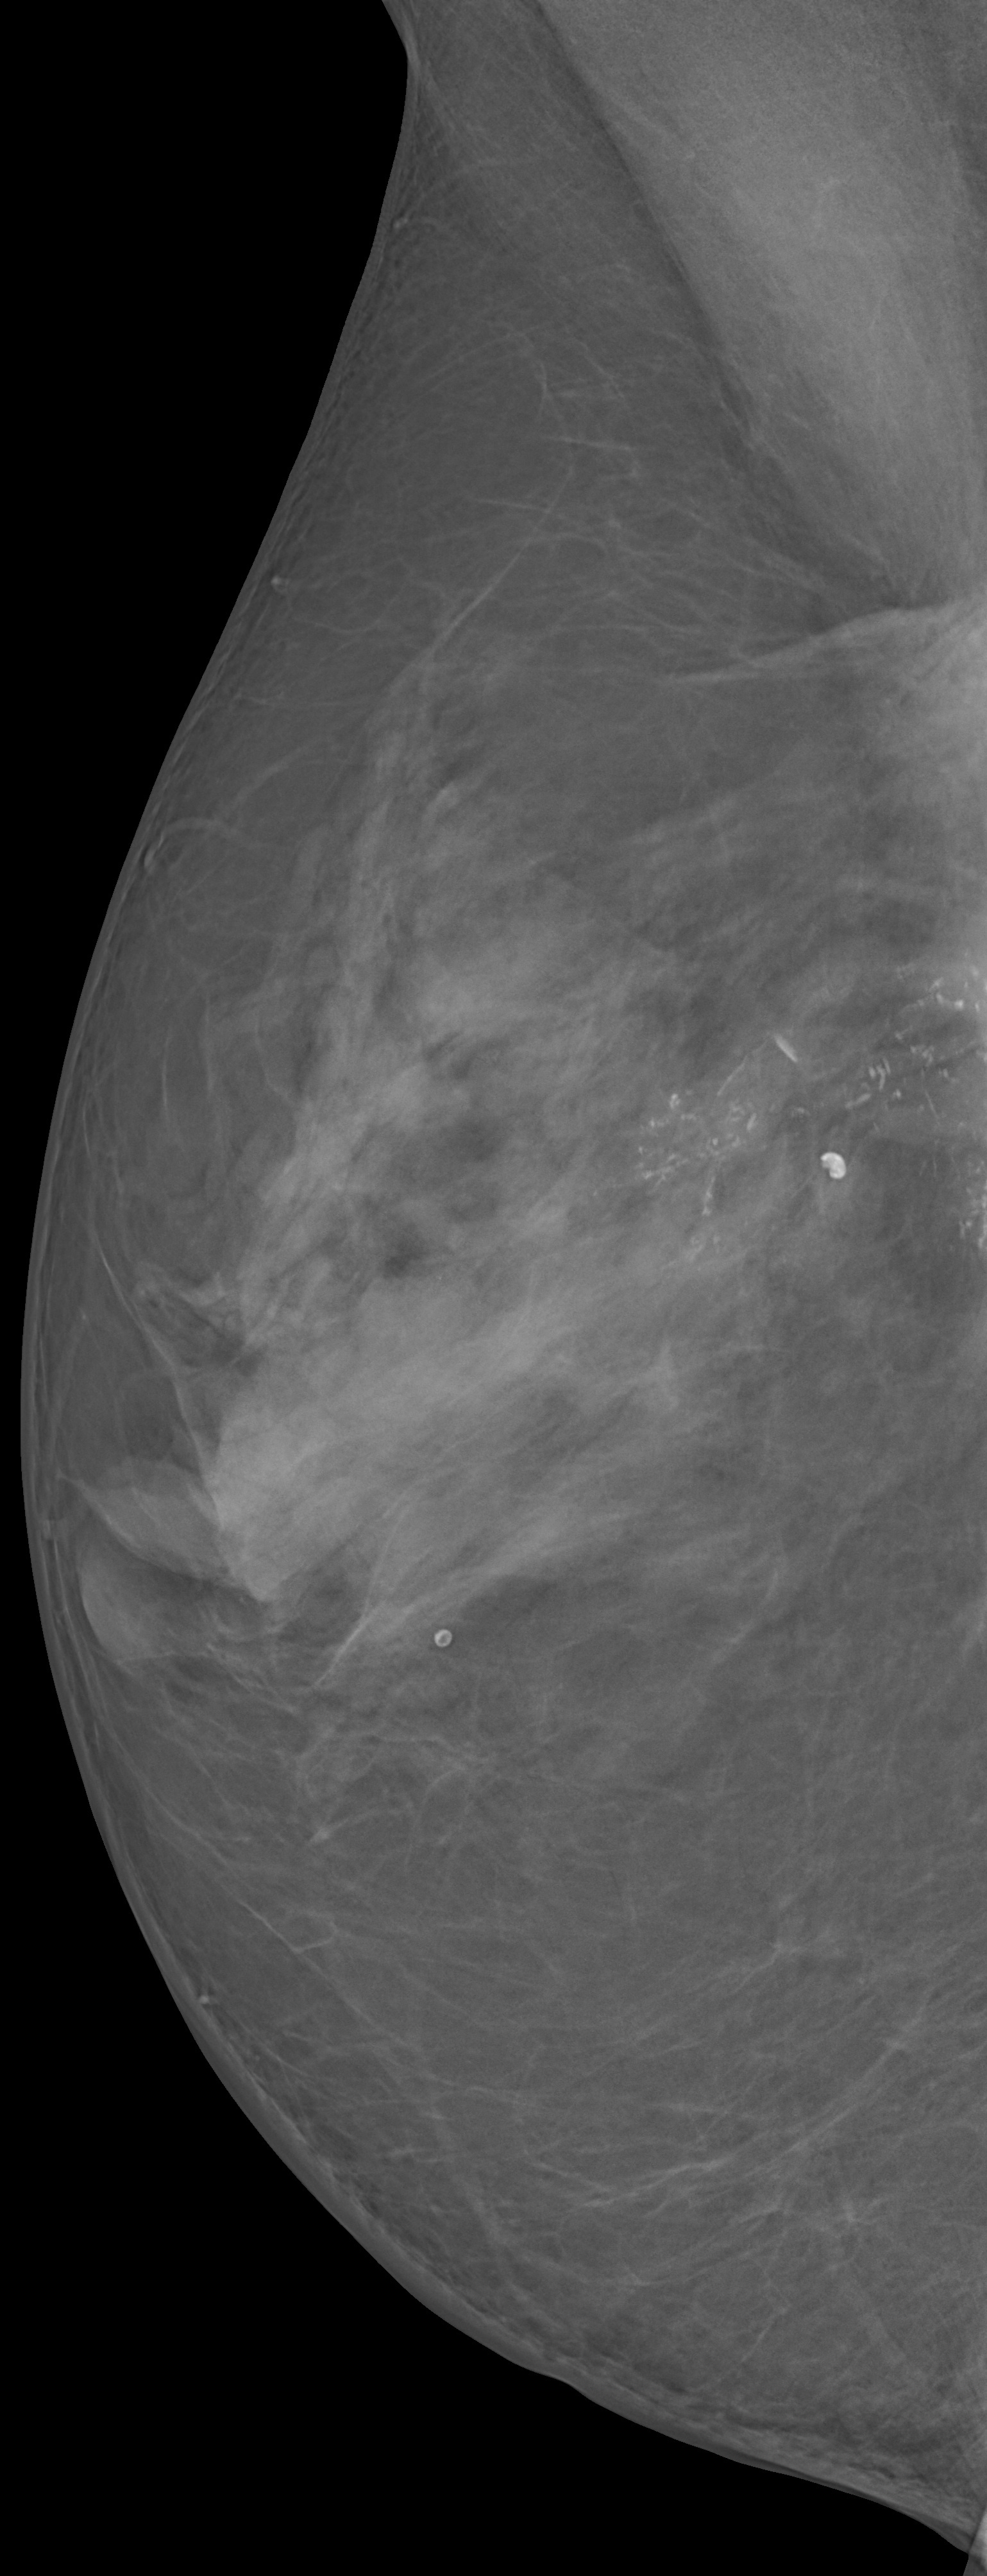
Mammogram of the right breast, mediolateral oblique view.
The image comes from a Philips system.
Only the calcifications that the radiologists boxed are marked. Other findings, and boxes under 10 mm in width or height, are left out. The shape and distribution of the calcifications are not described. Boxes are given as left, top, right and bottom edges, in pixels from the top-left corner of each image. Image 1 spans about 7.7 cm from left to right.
Marked microcalcifications in image 1: {"left": 609, "top": 951, "right": 987, "bottom": 1316}
Box size (width x height): about 30 x 28 mm
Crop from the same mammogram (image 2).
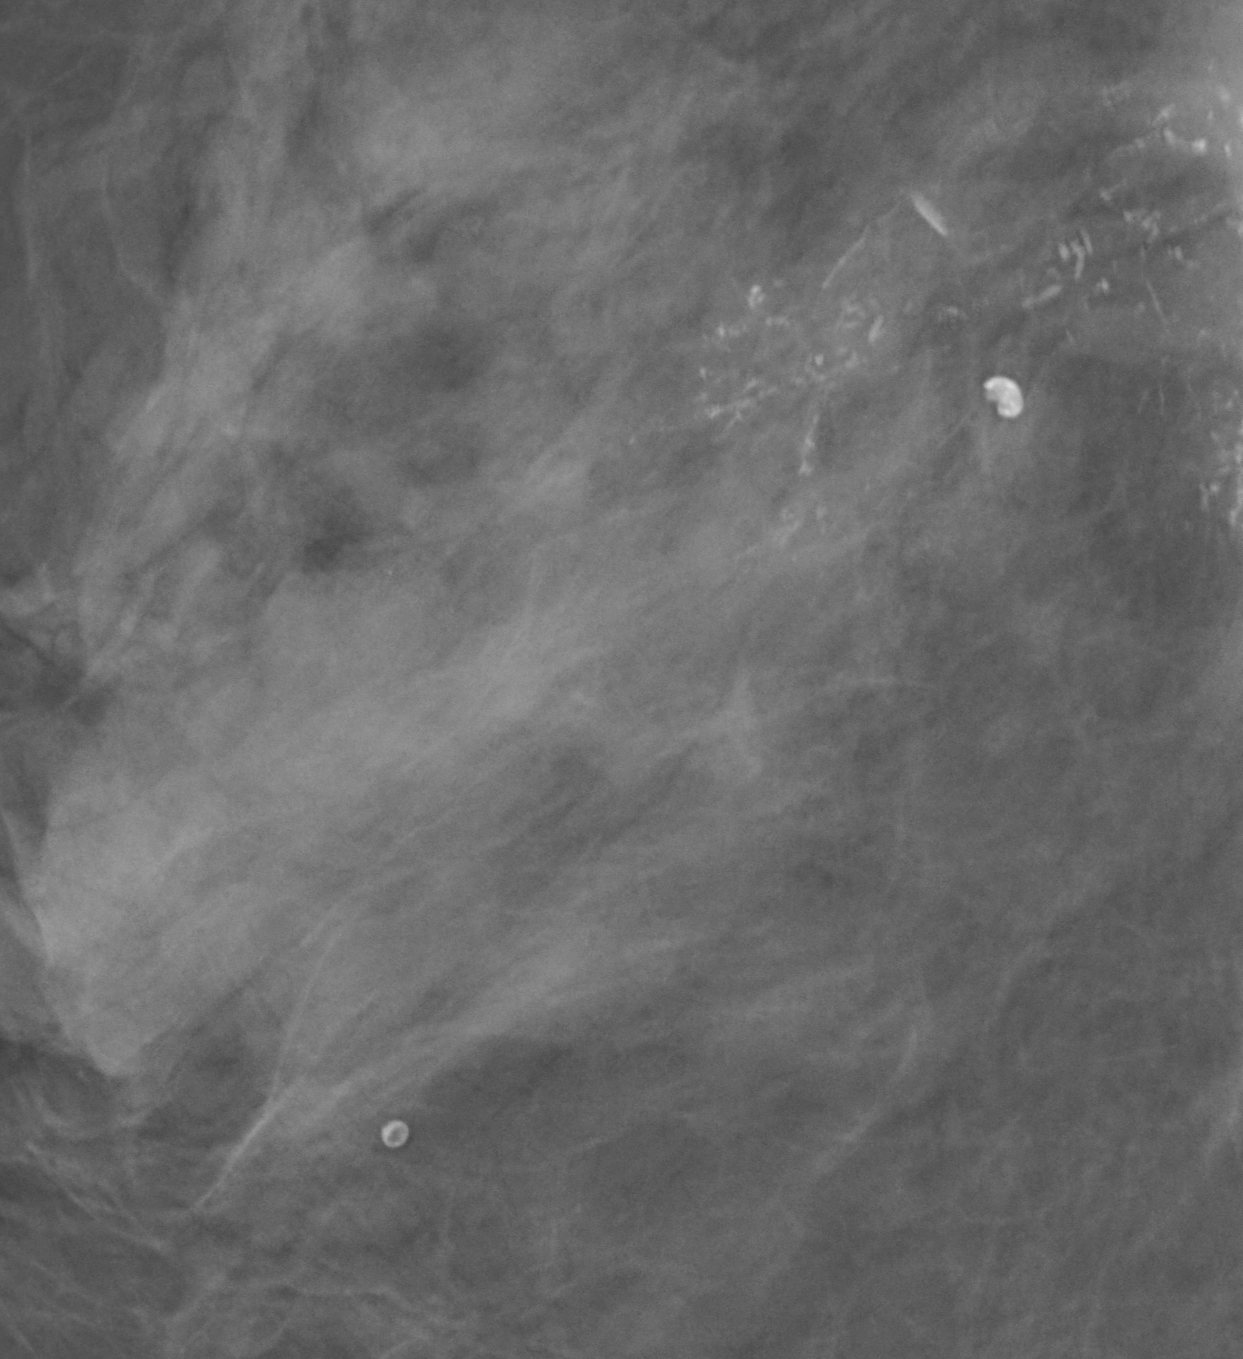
Marked microcalcifications in image 2: {"left": 653, "top": 63, "right": 1243, "bottom": 632}